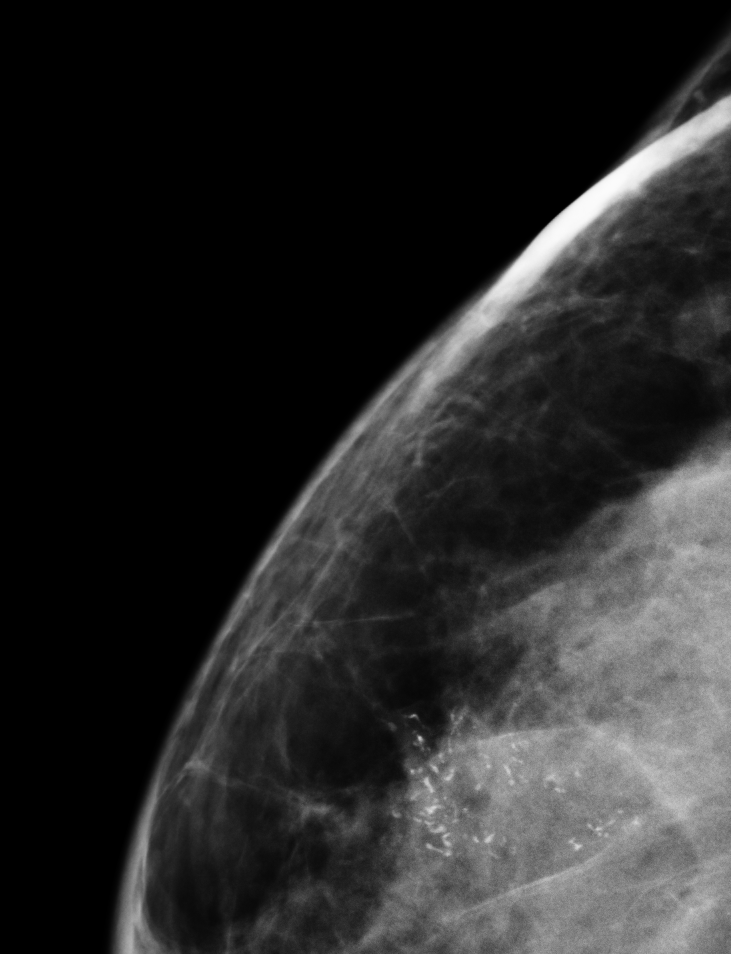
Part of a mammogram, cropped from the full view.
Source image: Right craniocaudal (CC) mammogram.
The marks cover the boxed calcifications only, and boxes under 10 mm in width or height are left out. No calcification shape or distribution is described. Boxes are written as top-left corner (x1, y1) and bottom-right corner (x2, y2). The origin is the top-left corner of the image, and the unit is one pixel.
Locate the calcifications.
Marked: calcifications, at (x1=374, y1=653, x2=650, y2=921).